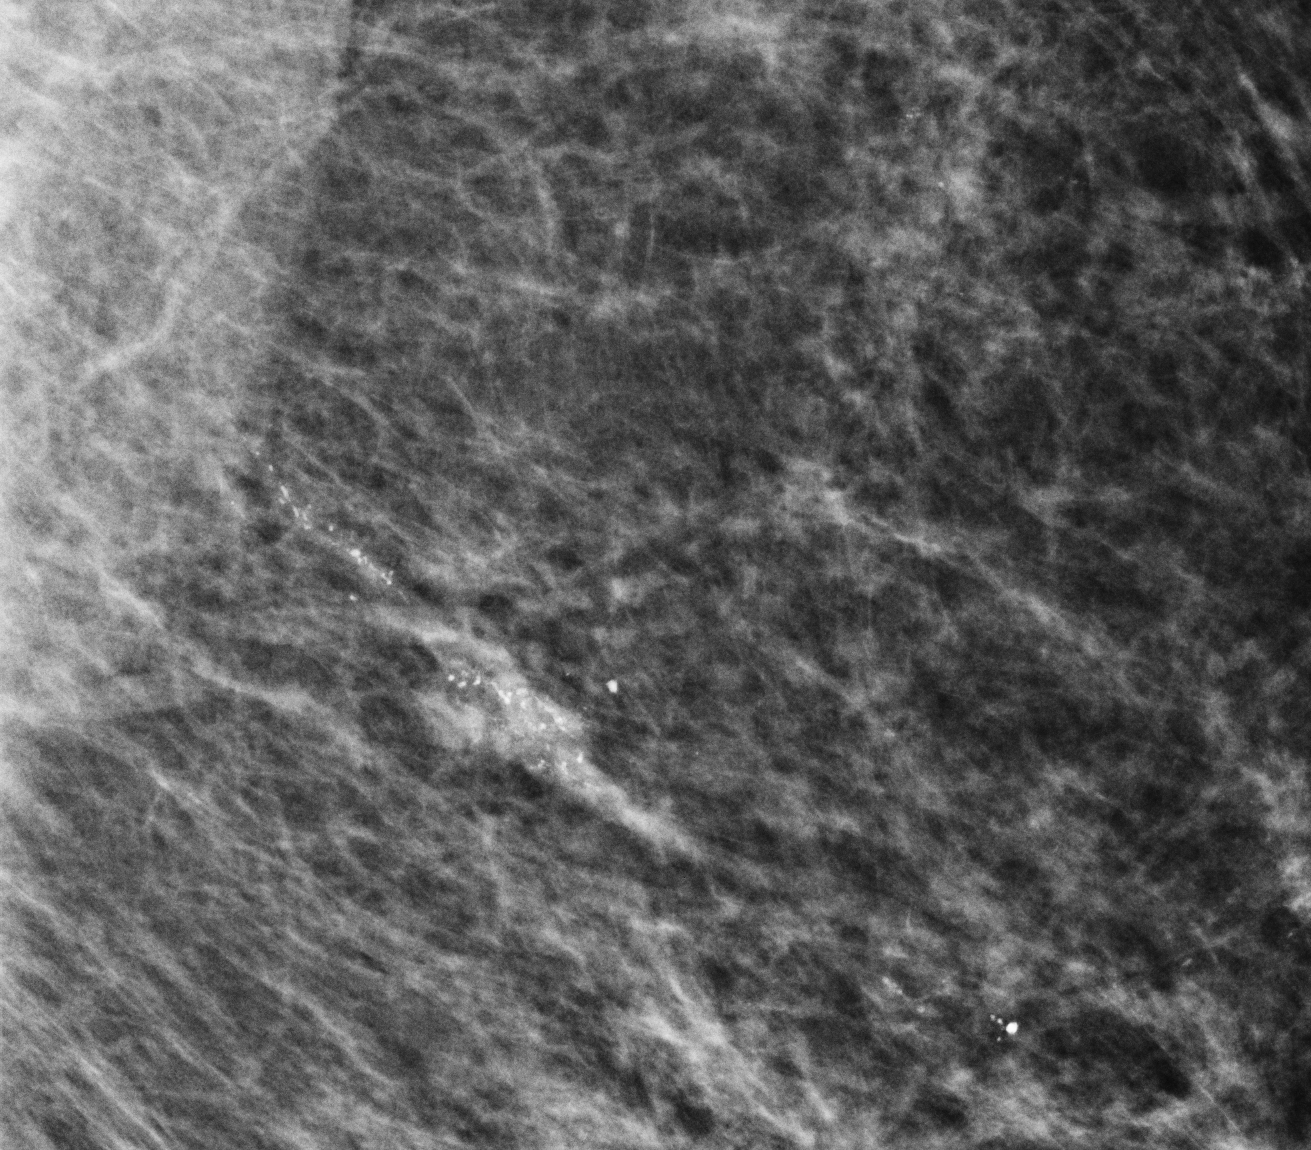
Part of a mammogram, cropped from the full view.
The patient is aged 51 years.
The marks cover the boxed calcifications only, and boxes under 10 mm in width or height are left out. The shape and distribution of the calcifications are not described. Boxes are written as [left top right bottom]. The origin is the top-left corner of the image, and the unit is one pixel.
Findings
In the image, two boxes mark microcalcifications, at [179 414 685 863] and [844 885 1138 1095].